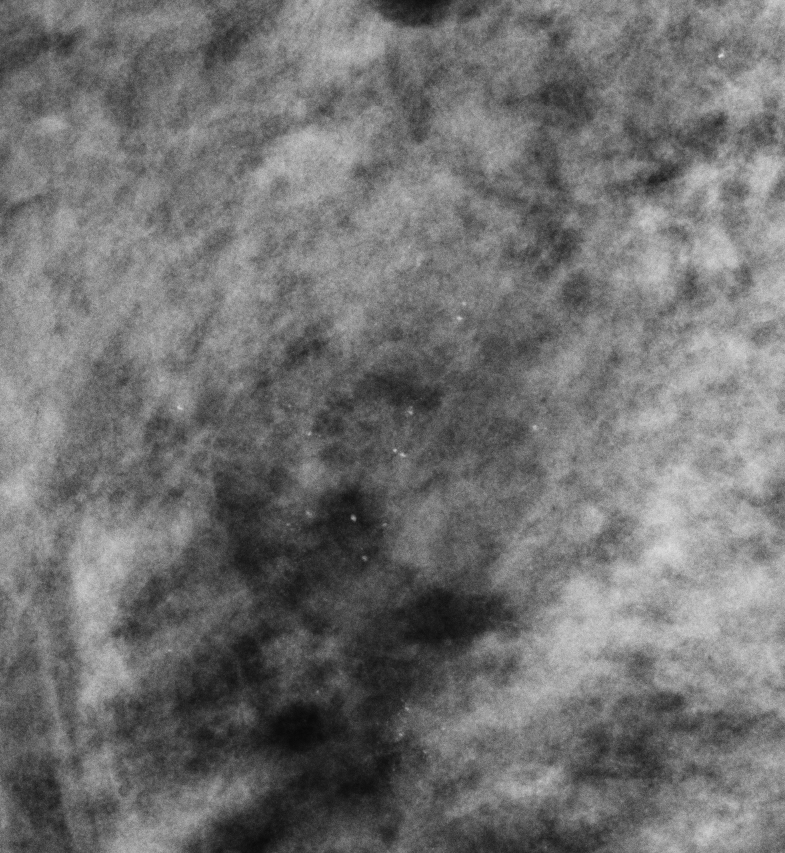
Close-up crop from a mammogram.
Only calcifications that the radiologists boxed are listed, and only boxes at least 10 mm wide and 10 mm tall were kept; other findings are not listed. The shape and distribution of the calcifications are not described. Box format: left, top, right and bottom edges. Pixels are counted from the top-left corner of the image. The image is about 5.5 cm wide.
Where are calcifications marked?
Marked: calcifications, at (left=251, top=295, right=508, bottom=607).
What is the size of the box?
Size of the box: about 18 x 22 mm (width x height).